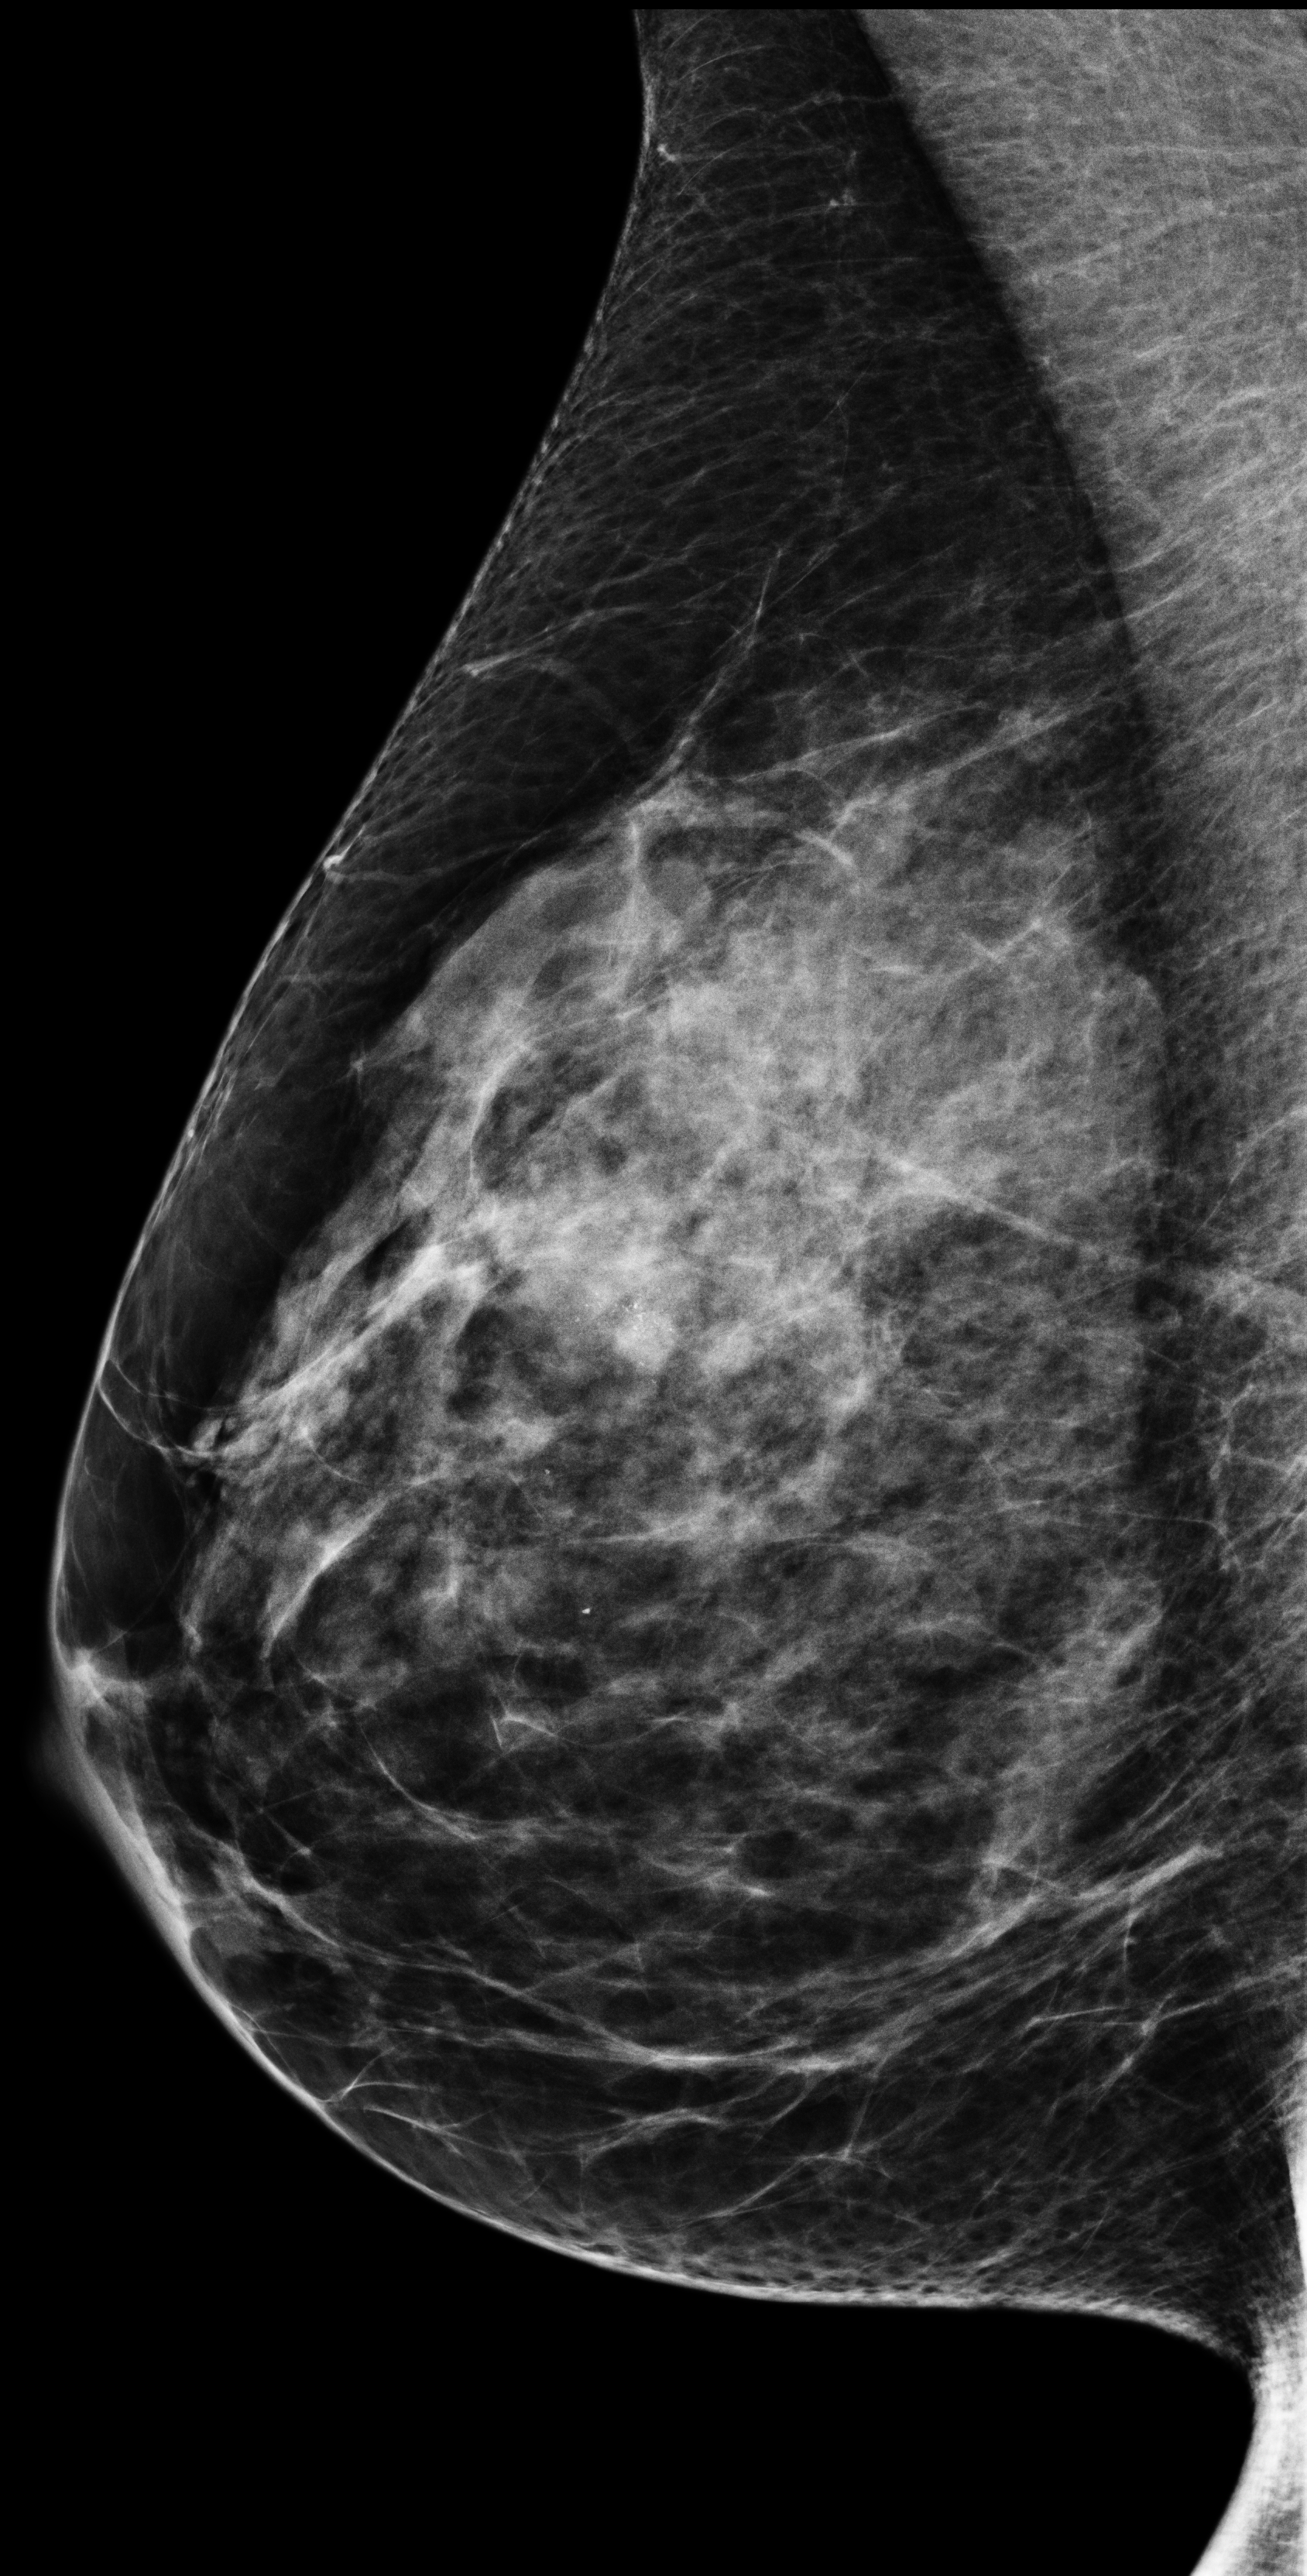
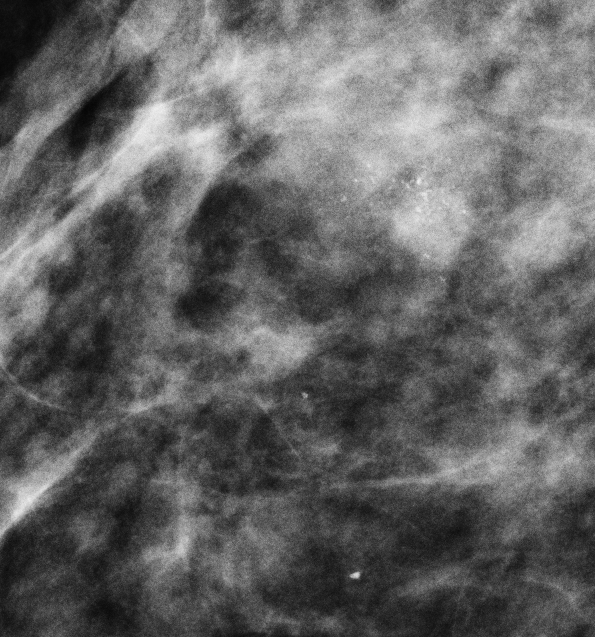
This is the mediolateral oblique view of the right breast.
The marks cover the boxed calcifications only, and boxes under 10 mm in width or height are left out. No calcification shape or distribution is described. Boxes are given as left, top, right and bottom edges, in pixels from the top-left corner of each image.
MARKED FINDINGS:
Marked in image 1: microcalcifications, at {"left": 547, "top": 1269, "right": 706, "bottom": 1386}.
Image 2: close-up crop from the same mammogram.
The radiologists marked microcalcifications in image 2: {"left": 305, "top": 134, "right": 510, "bottom": 285}.